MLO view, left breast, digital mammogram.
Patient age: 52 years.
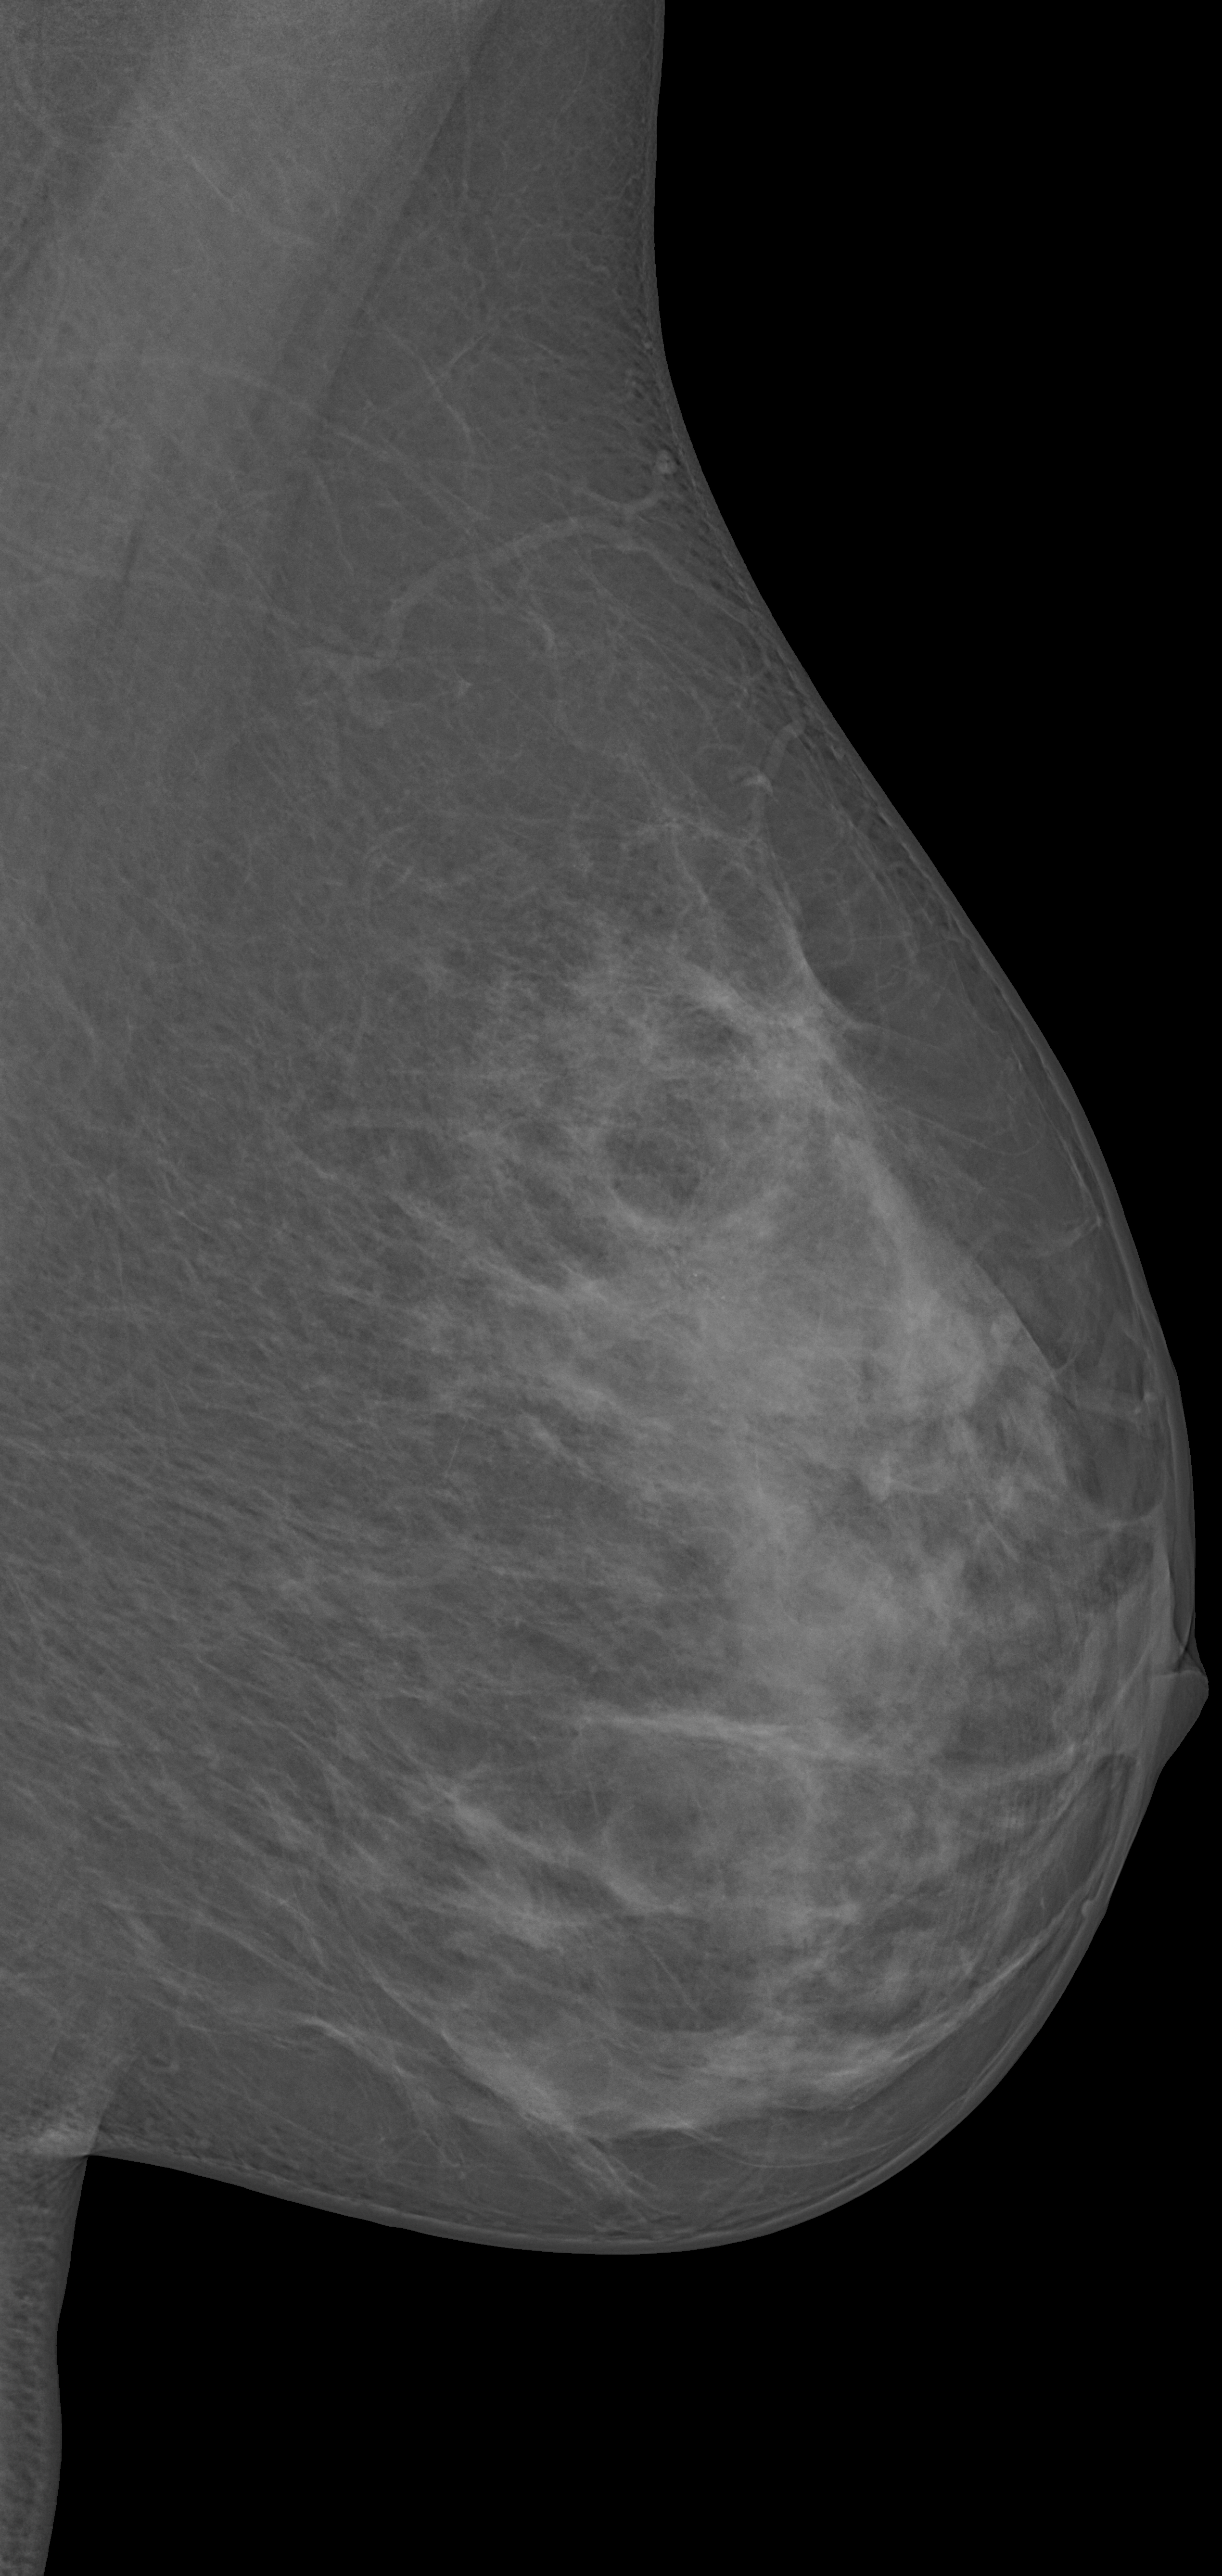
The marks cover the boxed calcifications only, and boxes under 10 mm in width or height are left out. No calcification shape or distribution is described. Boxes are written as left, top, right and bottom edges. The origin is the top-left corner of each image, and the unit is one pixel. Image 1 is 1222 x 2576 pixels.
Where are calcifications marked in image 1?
Marked in image 1: calcifications, at {"left": 672, "top": 970, "right": 831, "bottom": 1326}.
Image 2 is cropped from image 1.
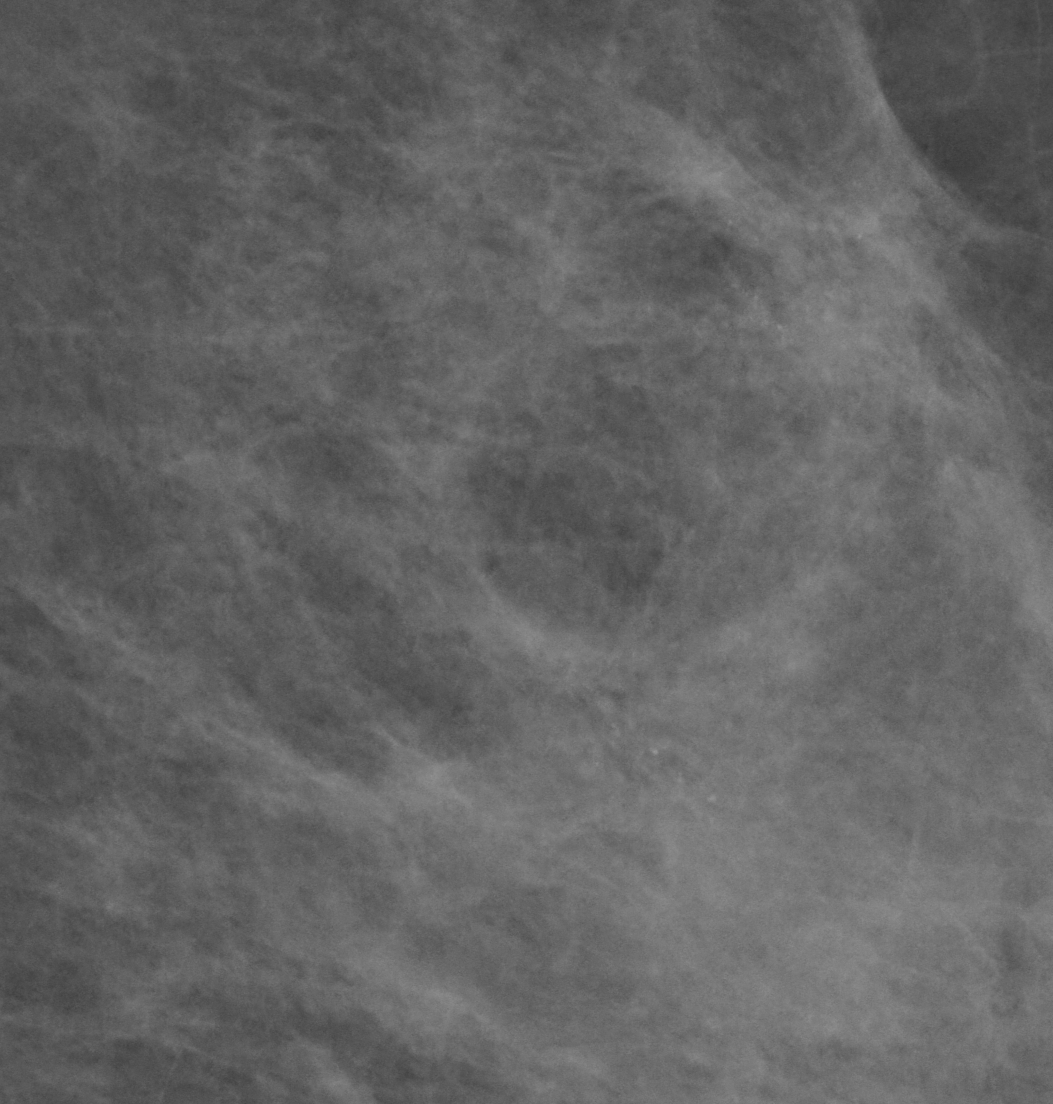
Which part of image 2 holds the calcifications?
In image 2, the box around the marked calcifications lies at {"left": 606, "top": 117, "right": 937, "bottom": 857}.